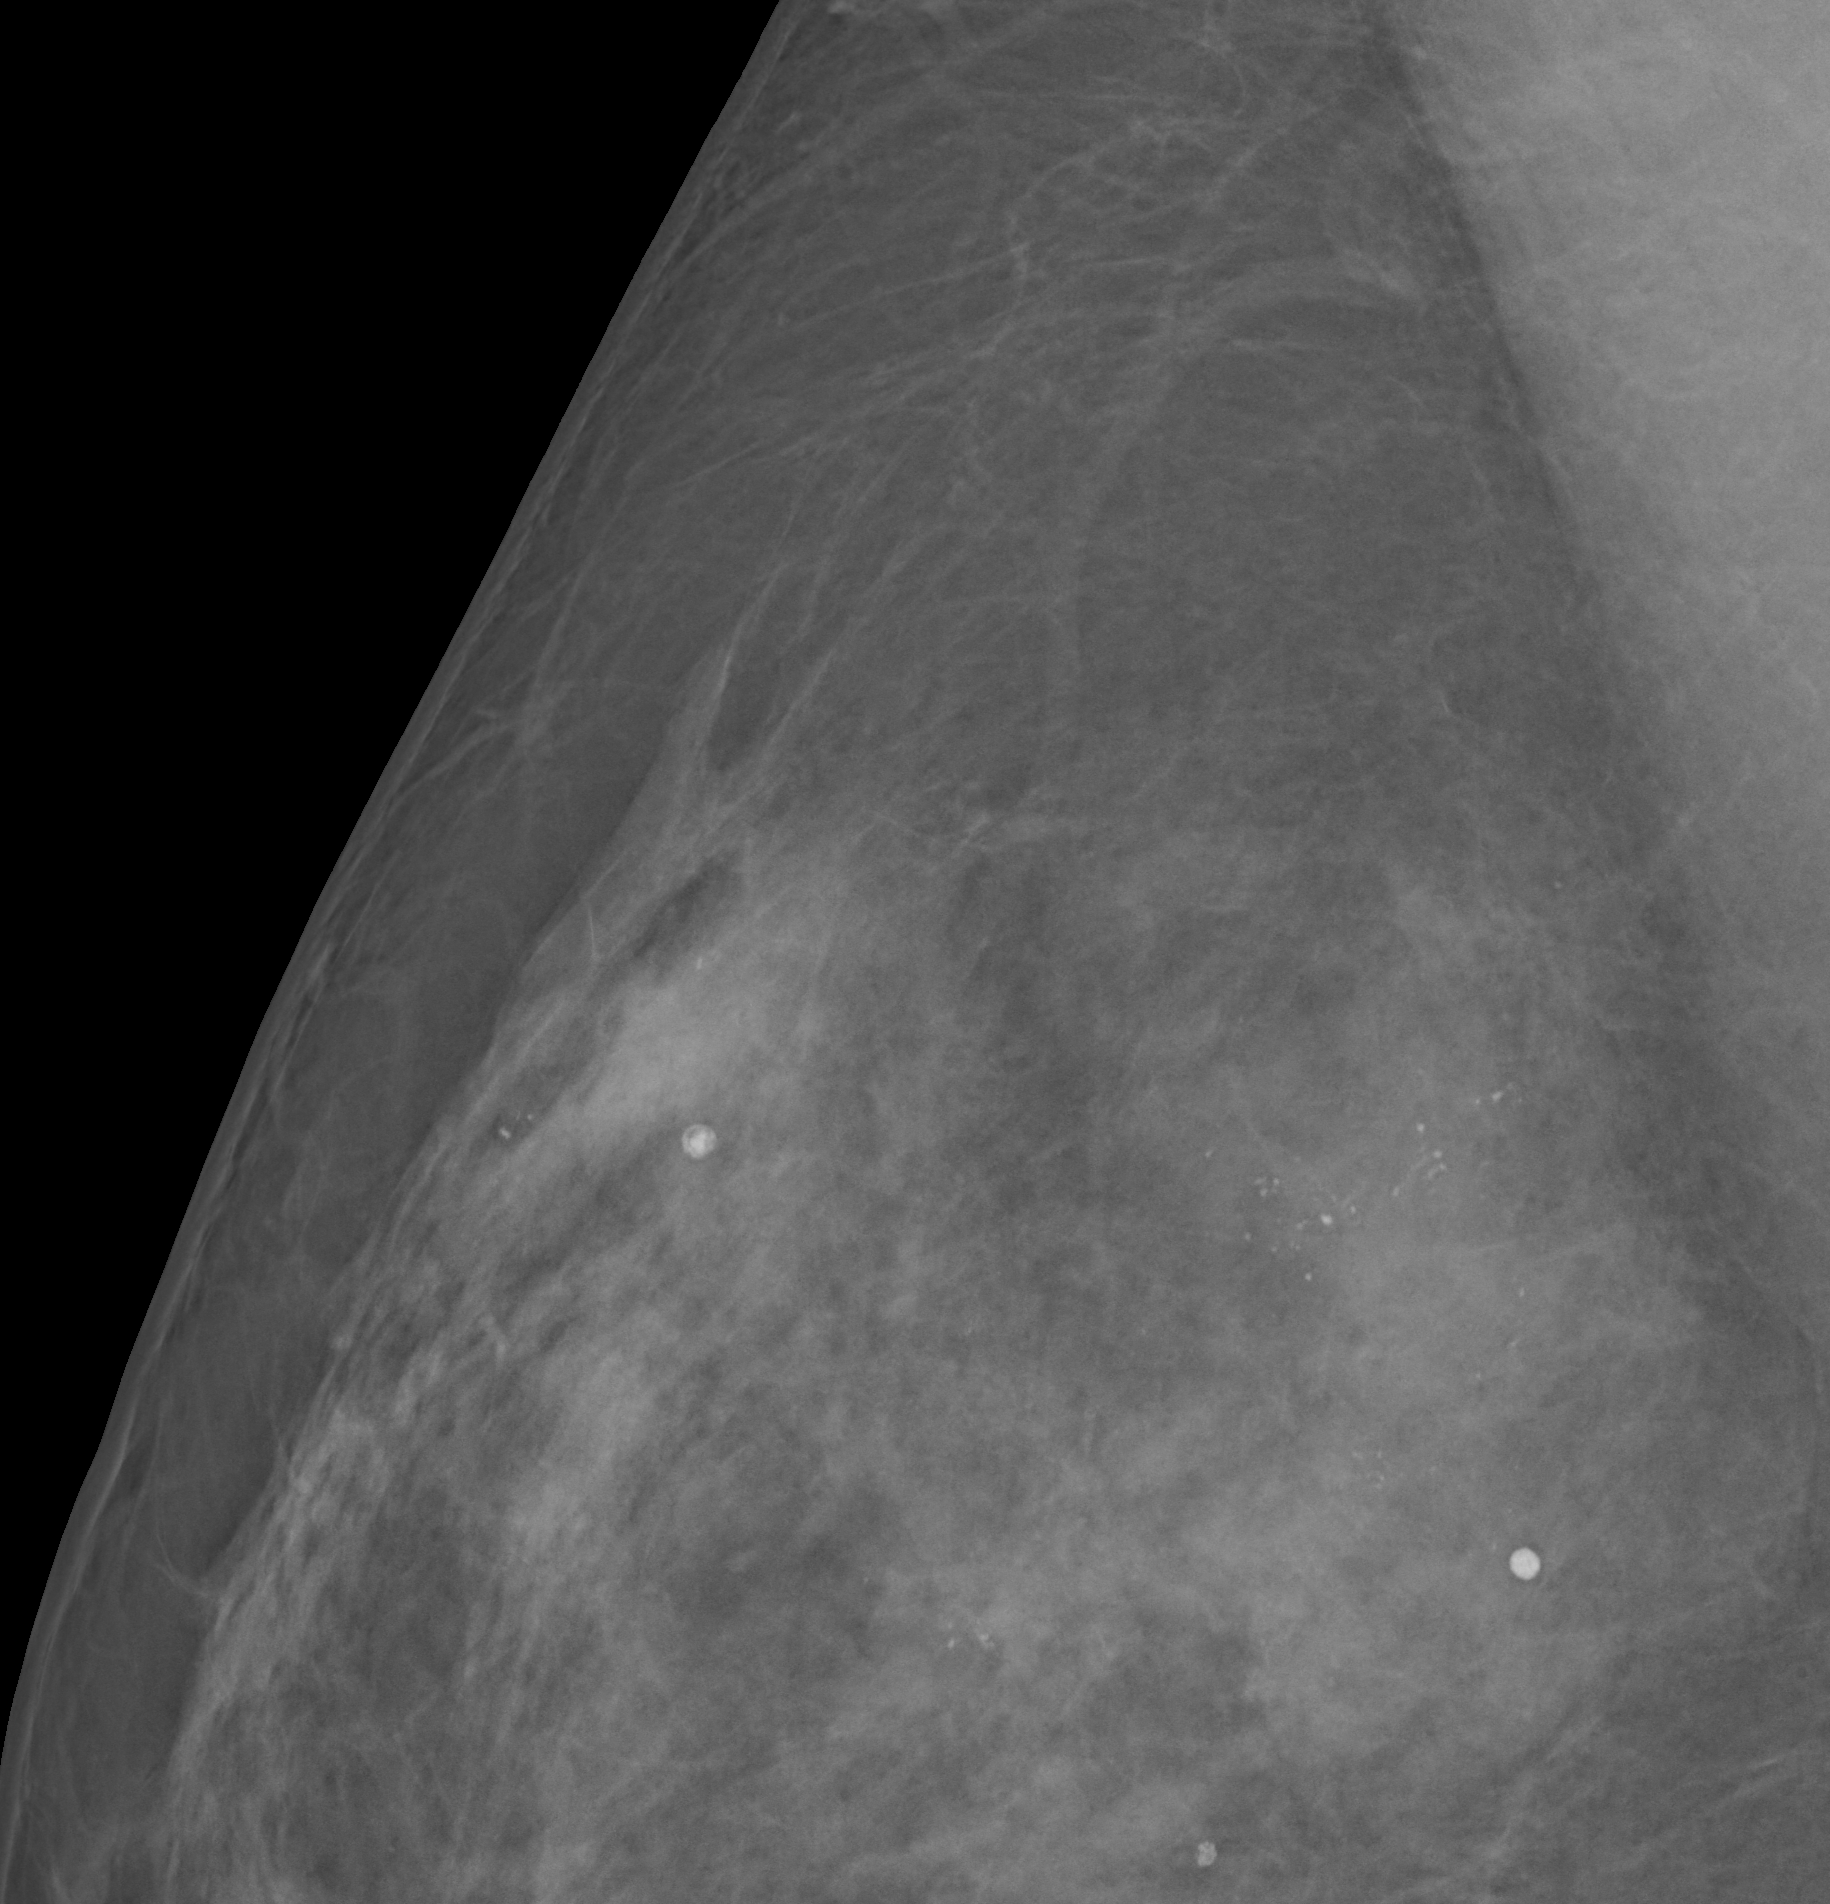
Close-up crop from a mammogram.
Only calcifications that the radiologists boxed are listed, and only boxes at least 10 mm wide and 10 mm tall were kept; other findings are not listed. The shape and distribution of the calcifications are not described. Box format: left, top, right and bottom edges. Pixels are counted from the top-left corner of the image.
Marked: calcifications, at (left=923, top=971, right=1640, bottom=1744).